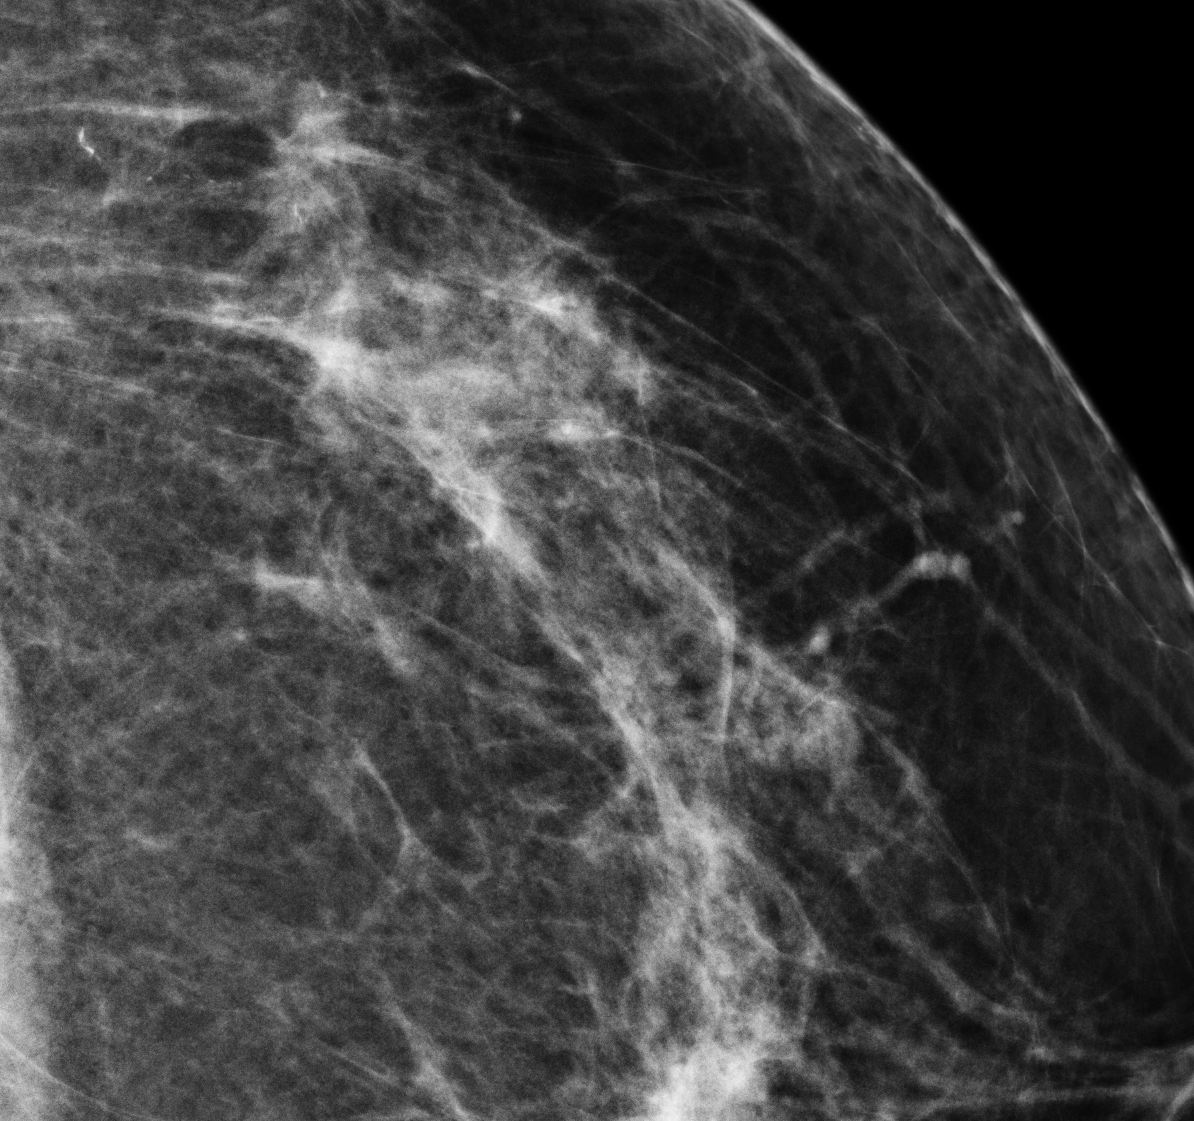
Part of a mammogram, cropped from the full view.
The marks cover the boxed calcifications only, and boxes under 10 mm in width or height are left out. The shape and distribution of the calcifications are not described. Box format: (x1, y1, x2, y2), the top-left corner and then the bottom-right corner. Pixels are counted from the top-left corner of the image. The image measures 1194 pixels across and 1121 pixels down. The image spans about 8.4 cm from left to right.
Marked: calcifications, at (67, 89, 429, 255).
The box measures about 25 x 12 mm (width x height).